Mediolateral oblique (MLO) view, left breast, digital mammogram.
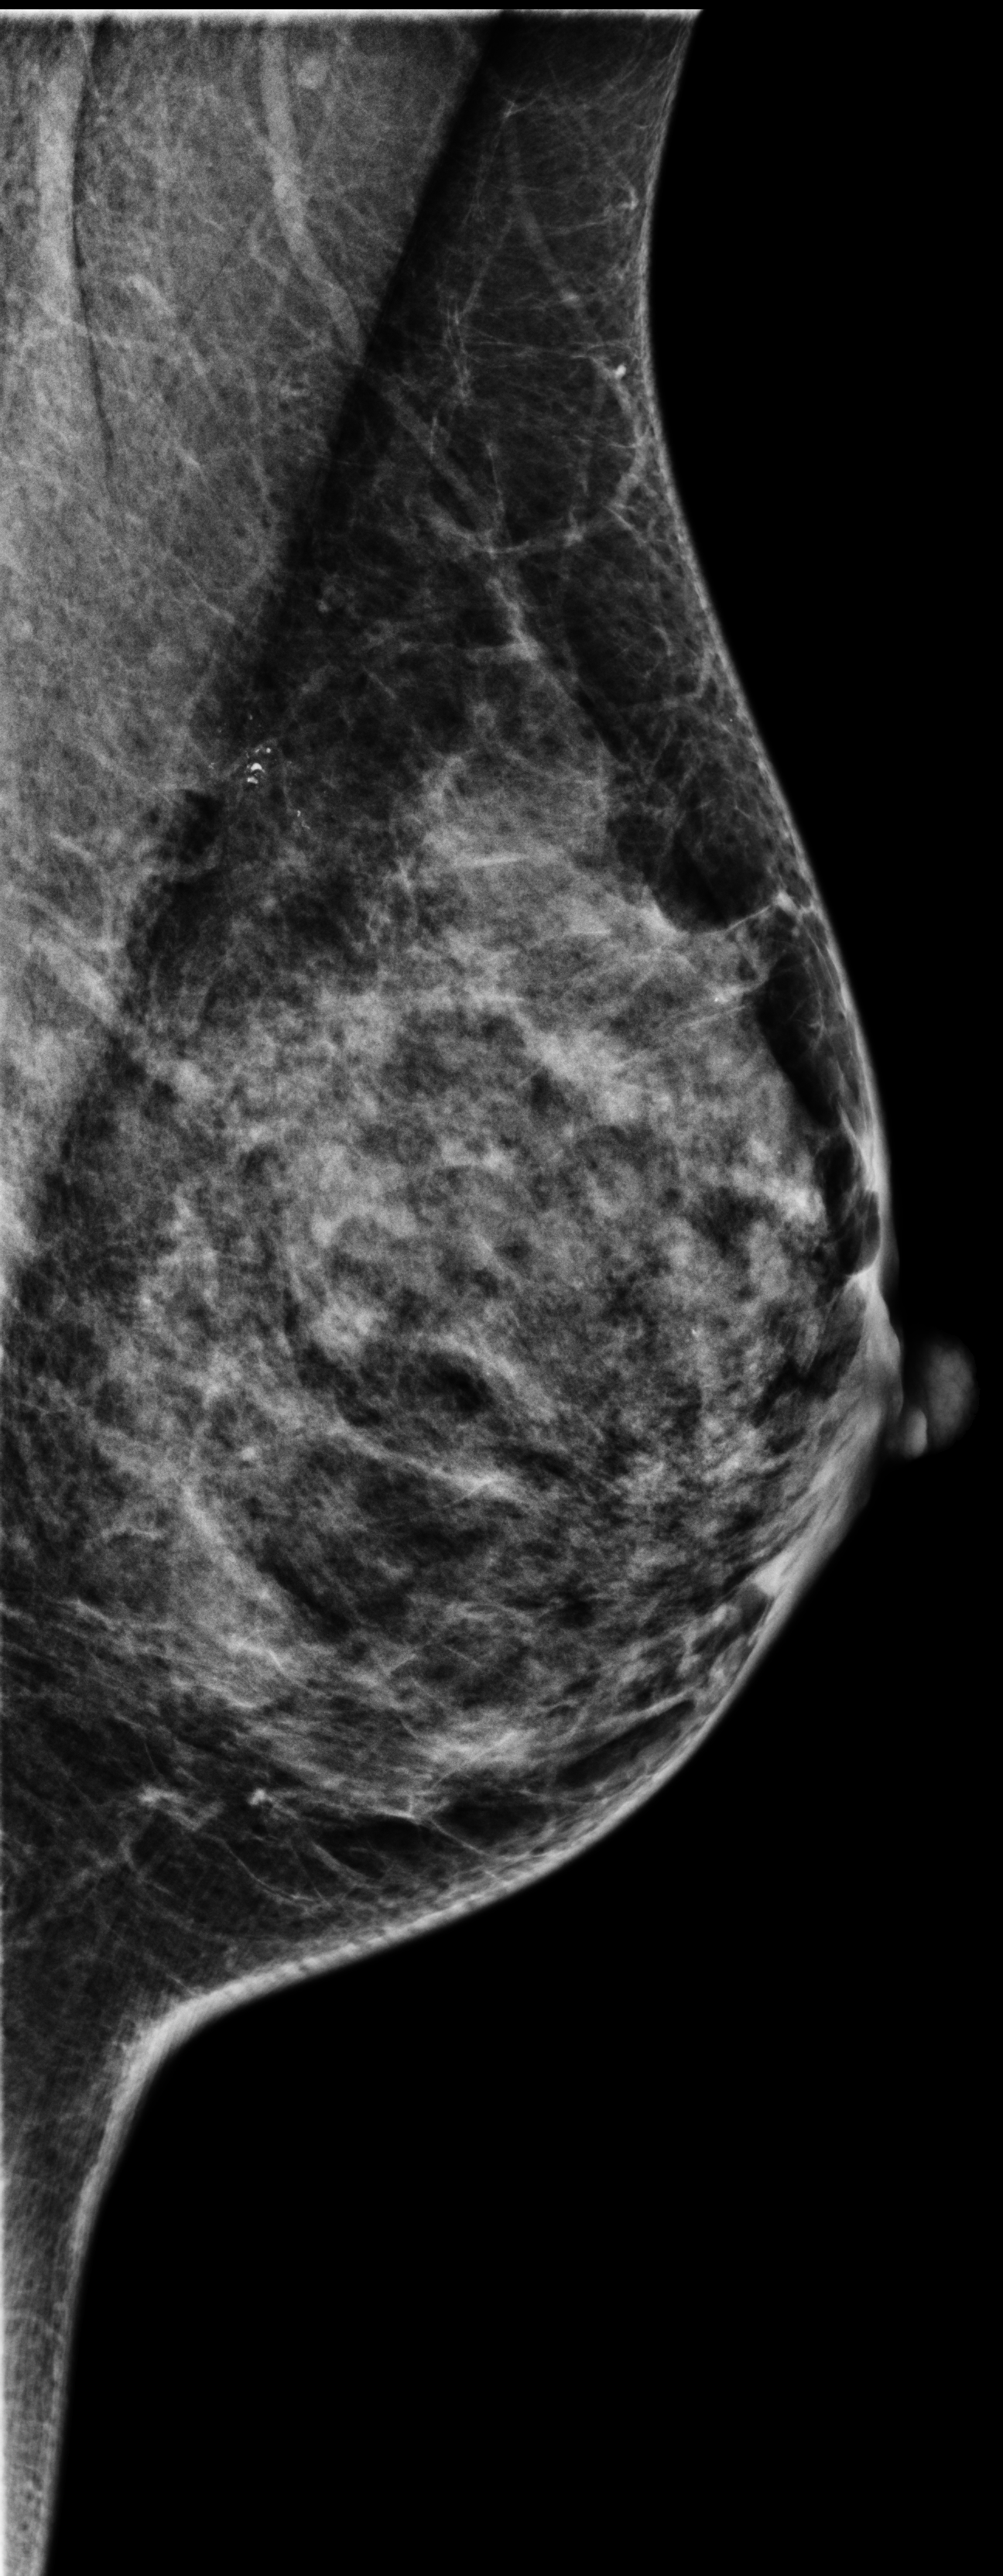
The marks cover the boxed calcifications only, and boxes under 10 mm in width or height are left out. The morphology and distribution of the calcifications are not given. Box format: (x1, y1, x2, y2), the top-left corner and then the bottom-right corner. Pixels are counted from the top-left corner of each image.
Calcifications are marked in image 1 (one box): (193, 714, 323, 843).
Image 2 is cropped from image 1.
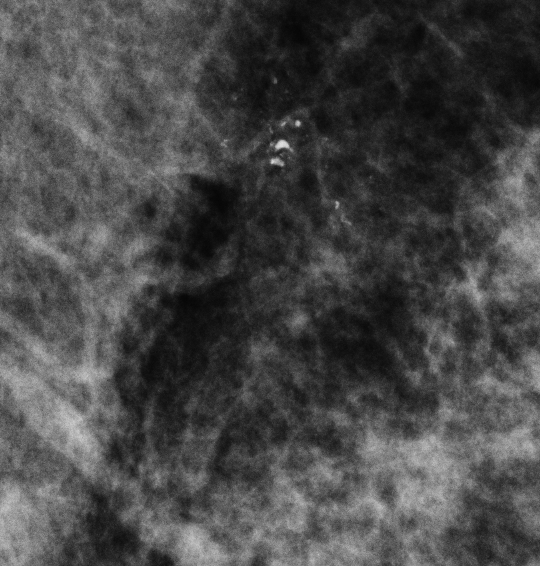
In image 2, the box around the marked calcifications lies at (200, 77, 368, 243).